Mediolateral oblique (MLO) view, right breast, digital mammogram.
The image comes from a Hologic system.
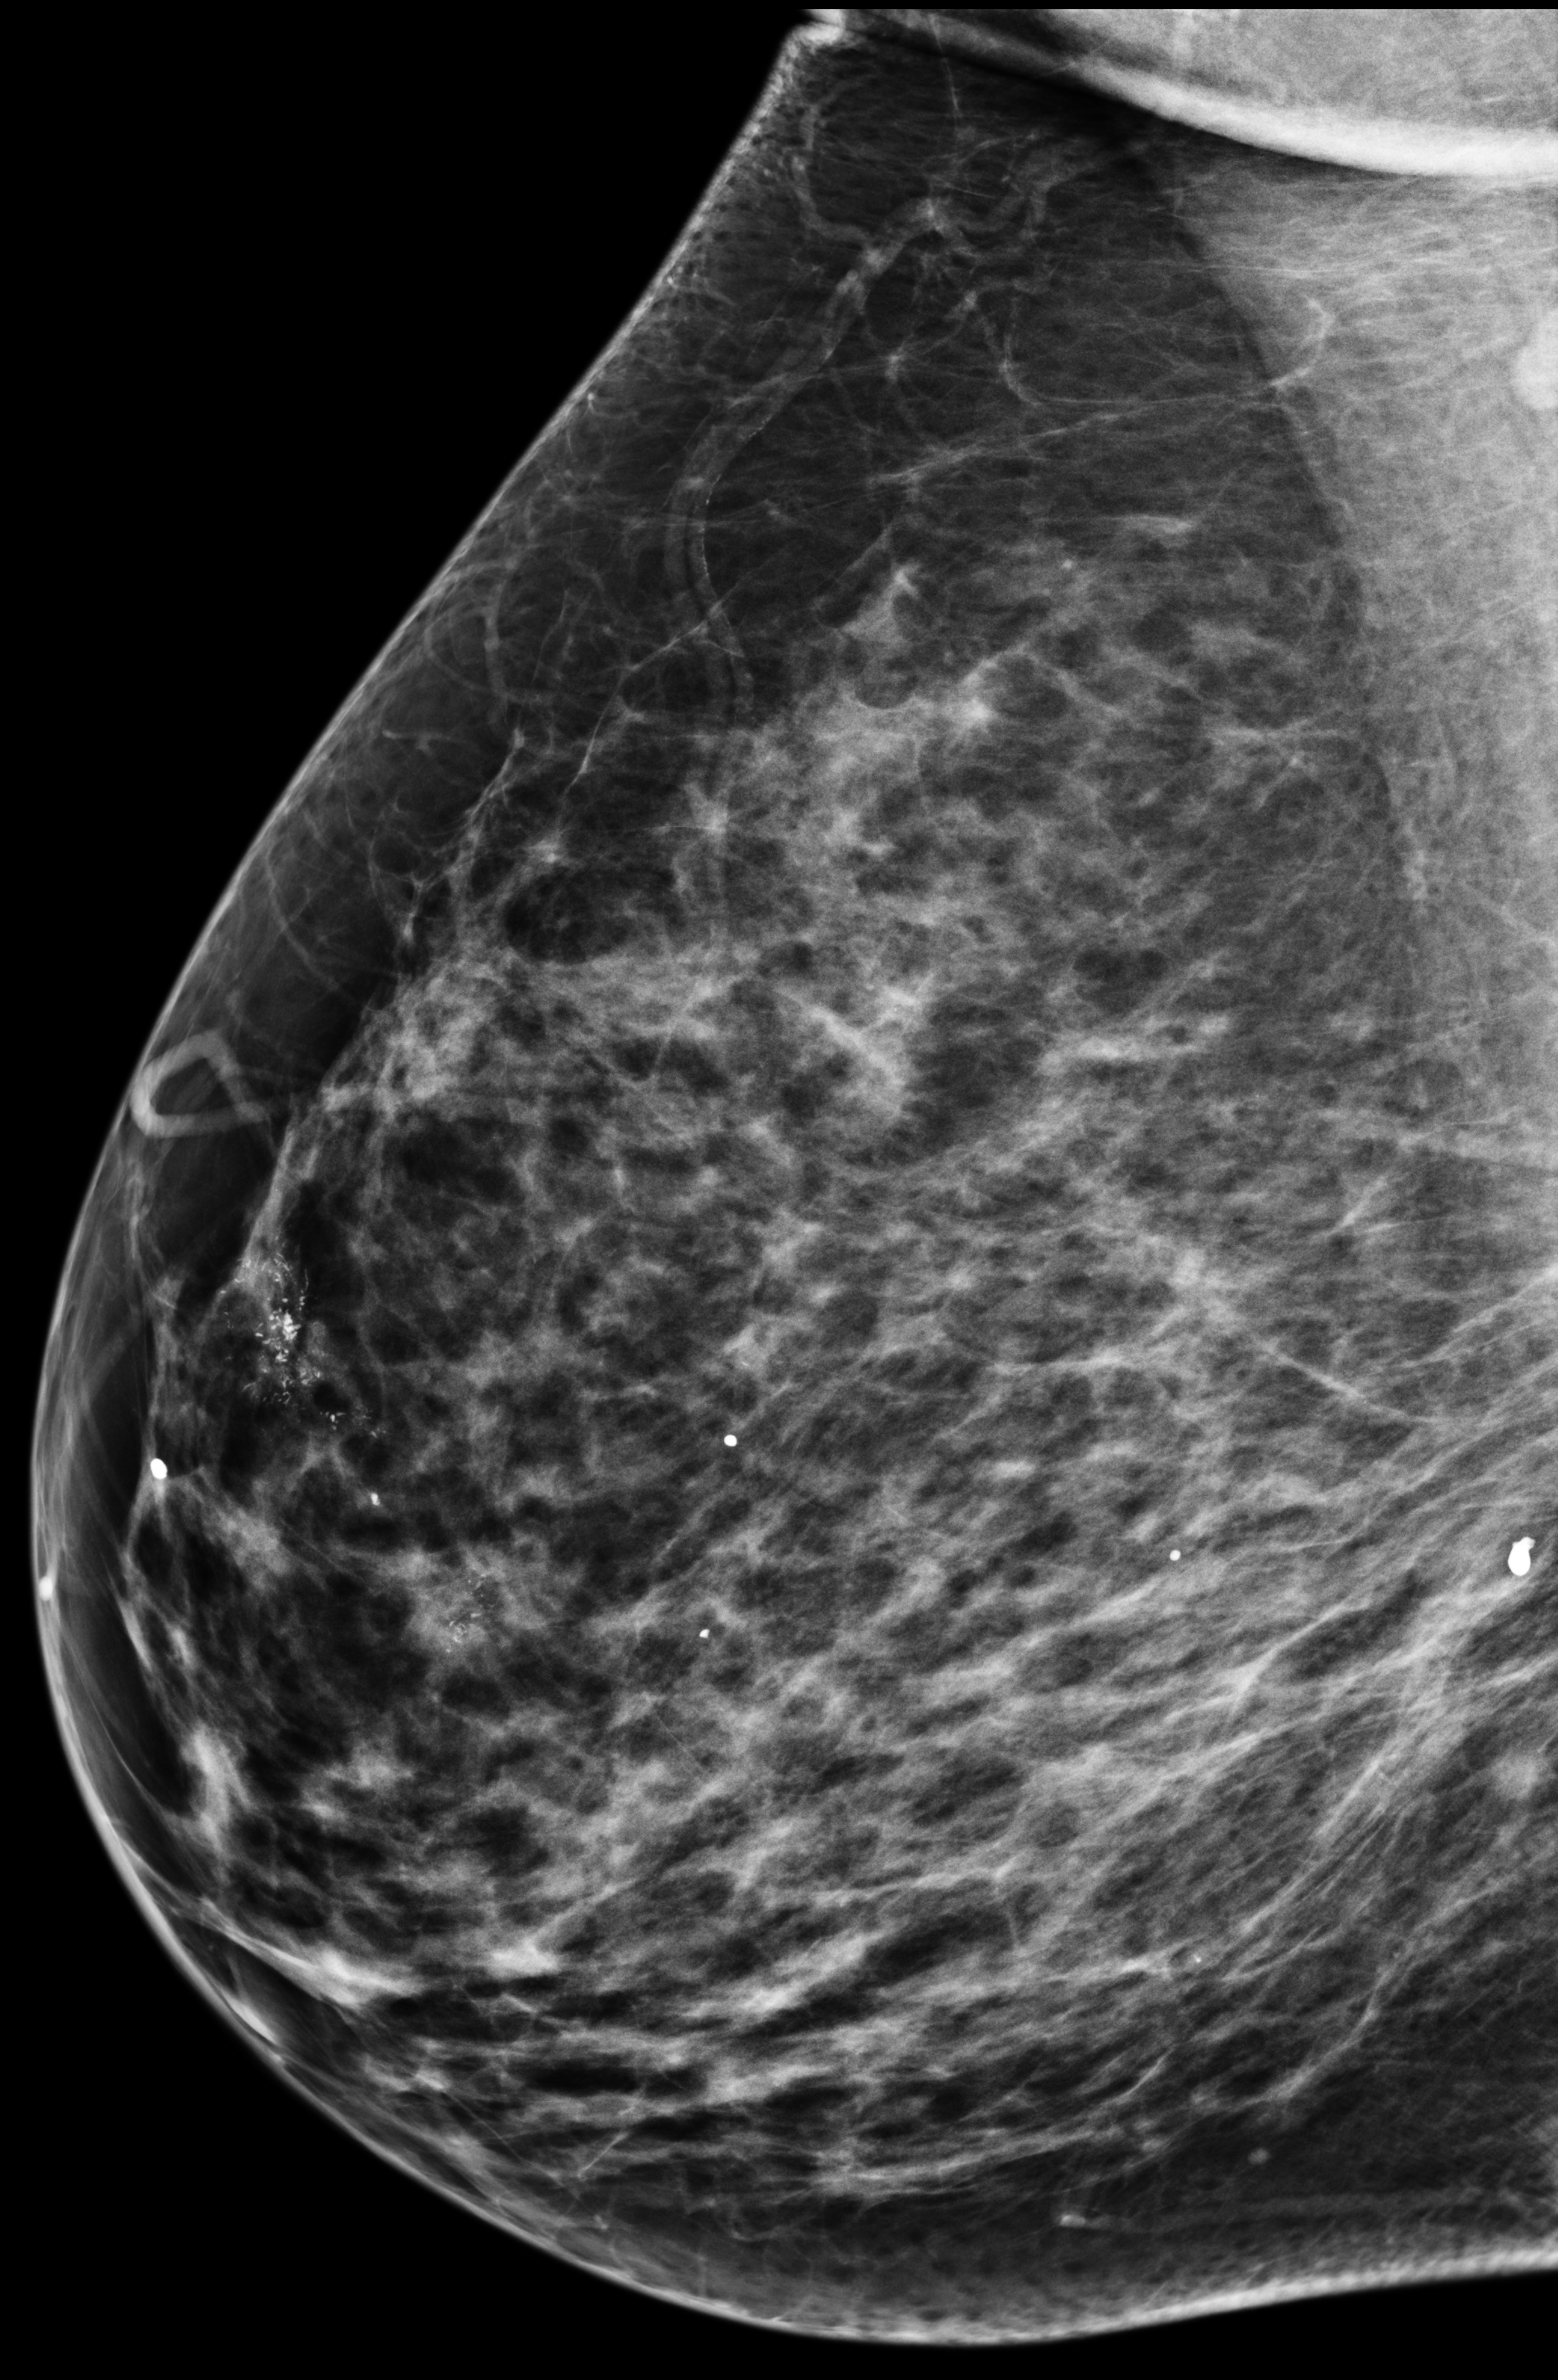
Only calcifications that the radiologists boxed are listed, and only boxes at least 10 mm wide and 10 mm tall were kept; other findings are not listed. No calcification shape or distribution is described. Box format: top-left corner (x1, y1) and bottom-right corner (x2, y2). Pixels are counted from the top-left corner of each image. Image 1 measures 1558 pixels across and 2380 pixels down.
Marked in image 1: calcifications, at {"x1": 220, "y1": 1200, "x2": 347, "y2": 1418} and {"x1": 384, "y1": 1531, "x2": 550, "y2": 1672}.
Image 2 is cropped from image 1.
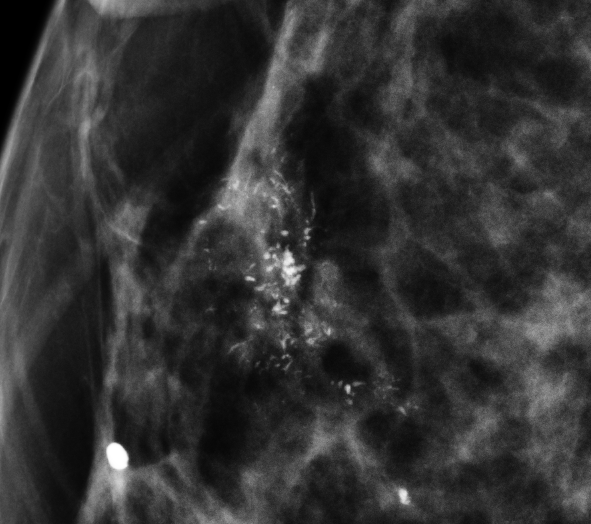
The marked calcifications lie within {"x1": 198, "y1": 100, "x2": 367, "y2": 389} in image 2.
Image 2 contains the first of the boxes listed for image 1.
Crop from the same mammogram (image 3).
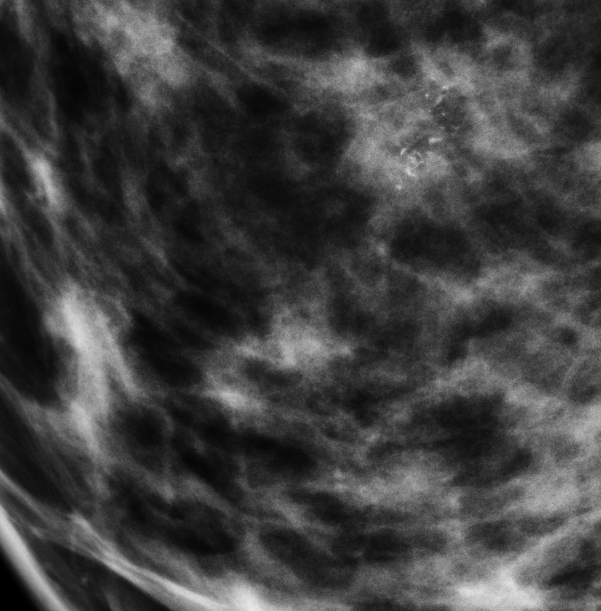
In image 3, the box around the marked calcifications lies at {"x1": 314, "y1": 29, "x2": 533, "y2": 216}.
Image 3 contains the second of the boxes listed for image 1.